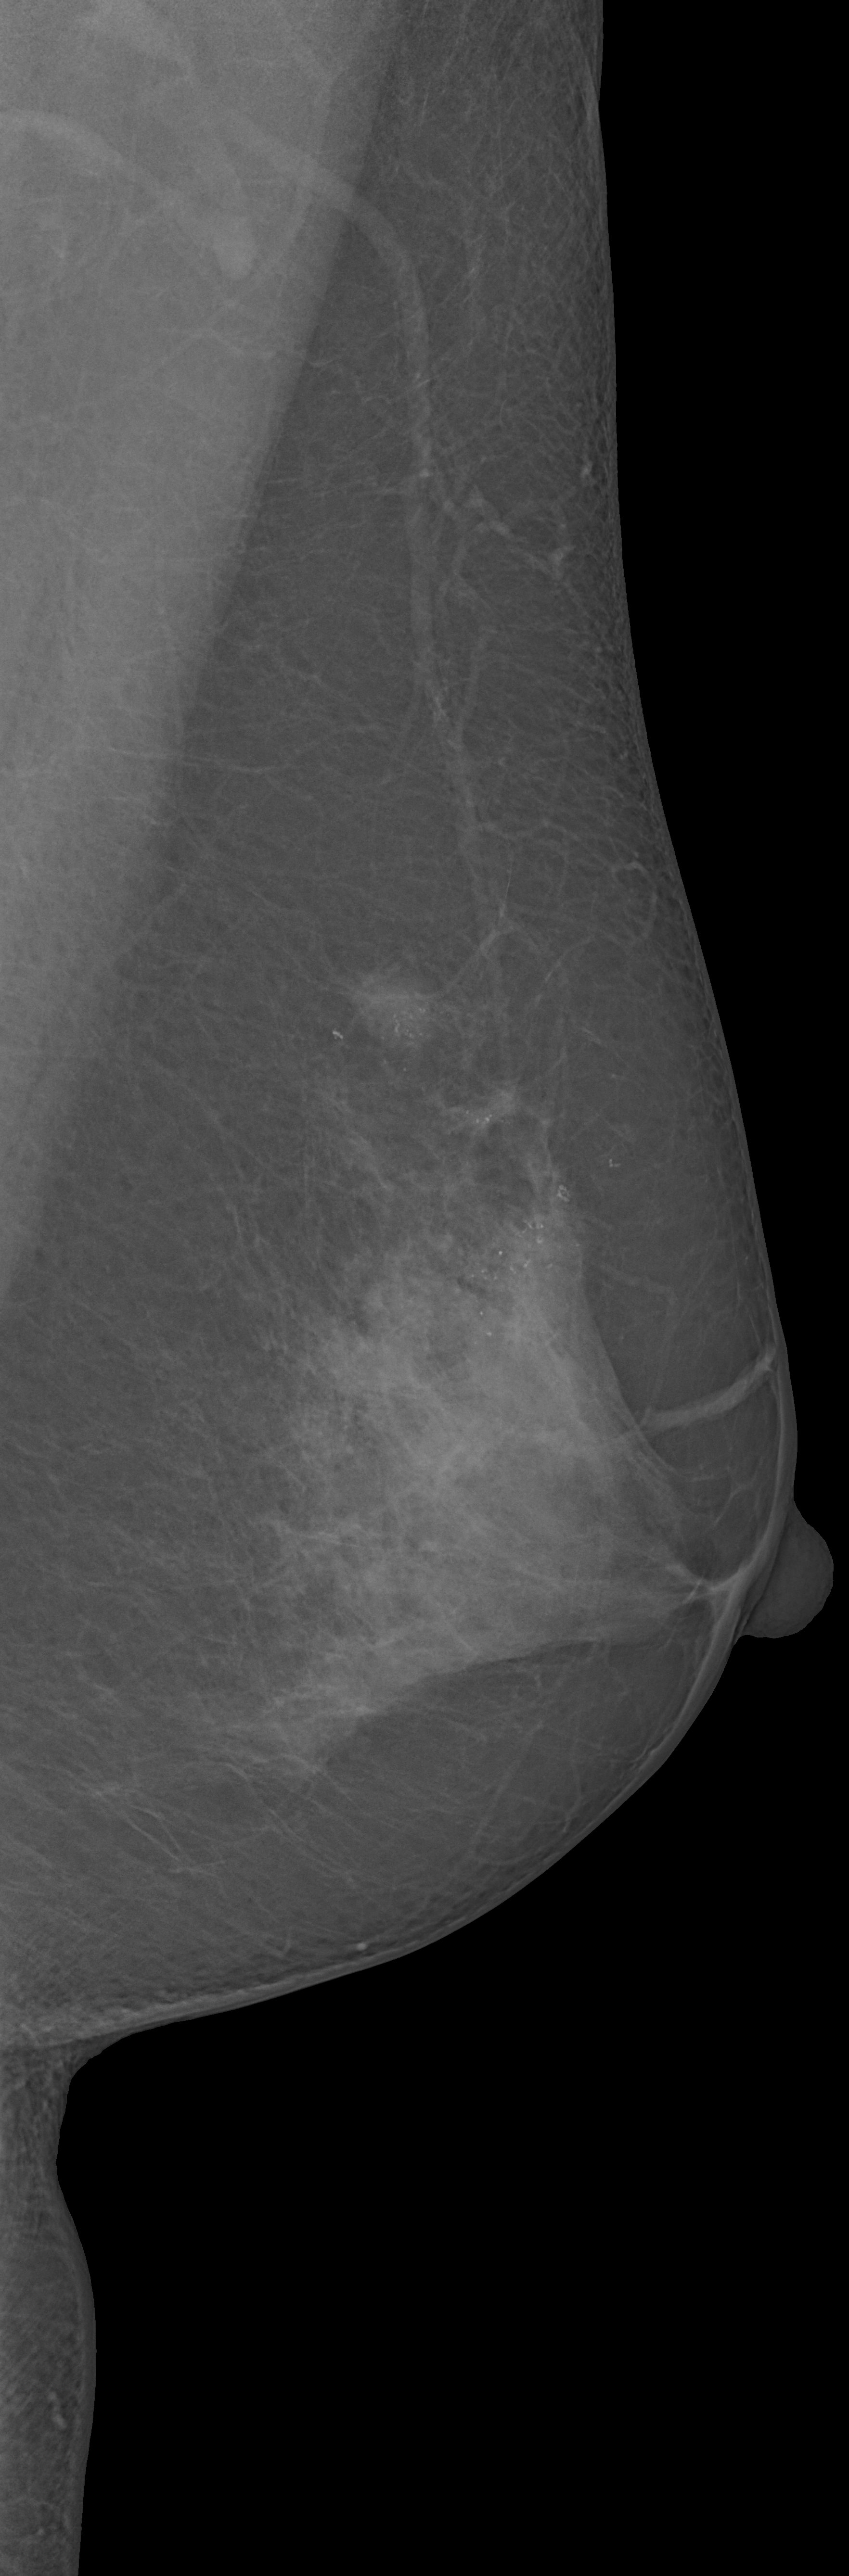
This is the MLO view of the left breast.
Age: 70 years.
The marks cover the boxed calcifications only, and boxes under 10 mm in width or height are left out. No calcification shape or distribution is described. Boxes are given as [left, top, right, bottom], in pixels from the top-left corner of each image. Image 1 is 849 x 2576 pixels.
The radiologists marked microcalcifications in image 1: [440, 1083, 583, 1360].
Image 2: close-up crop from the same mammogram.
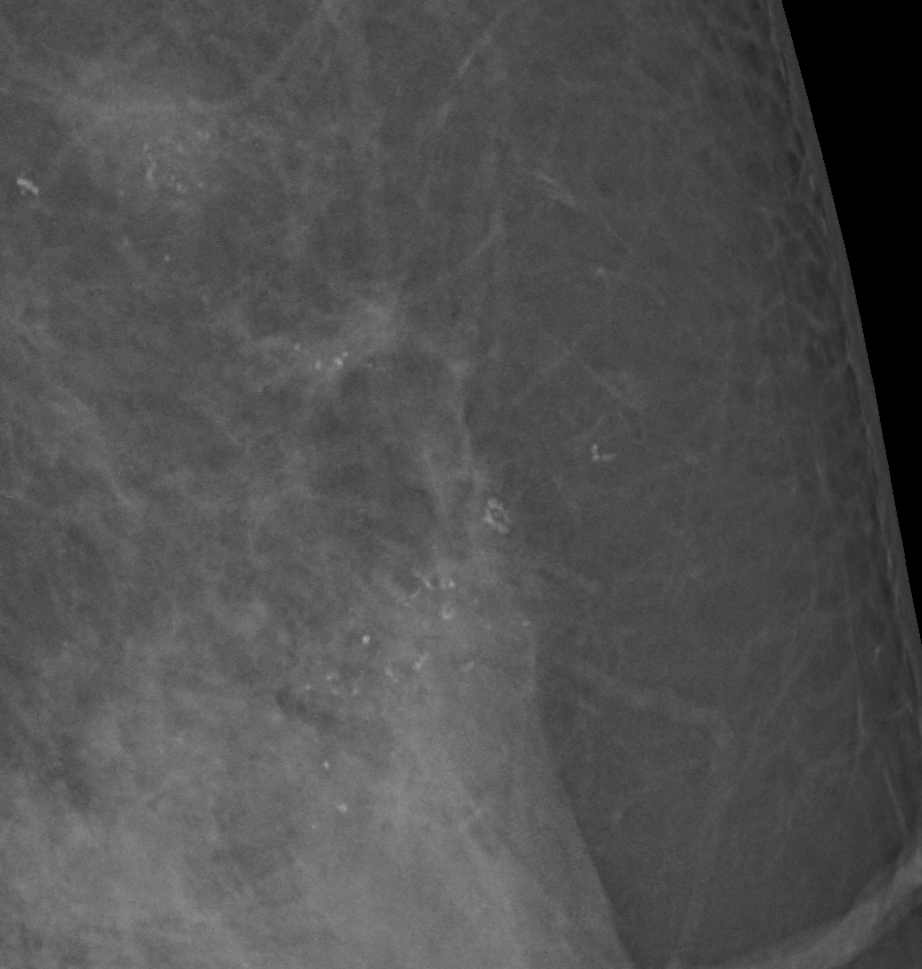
Within this crop (image 2) the box around the marked calcifications lies at [240, 286, 538, 863].